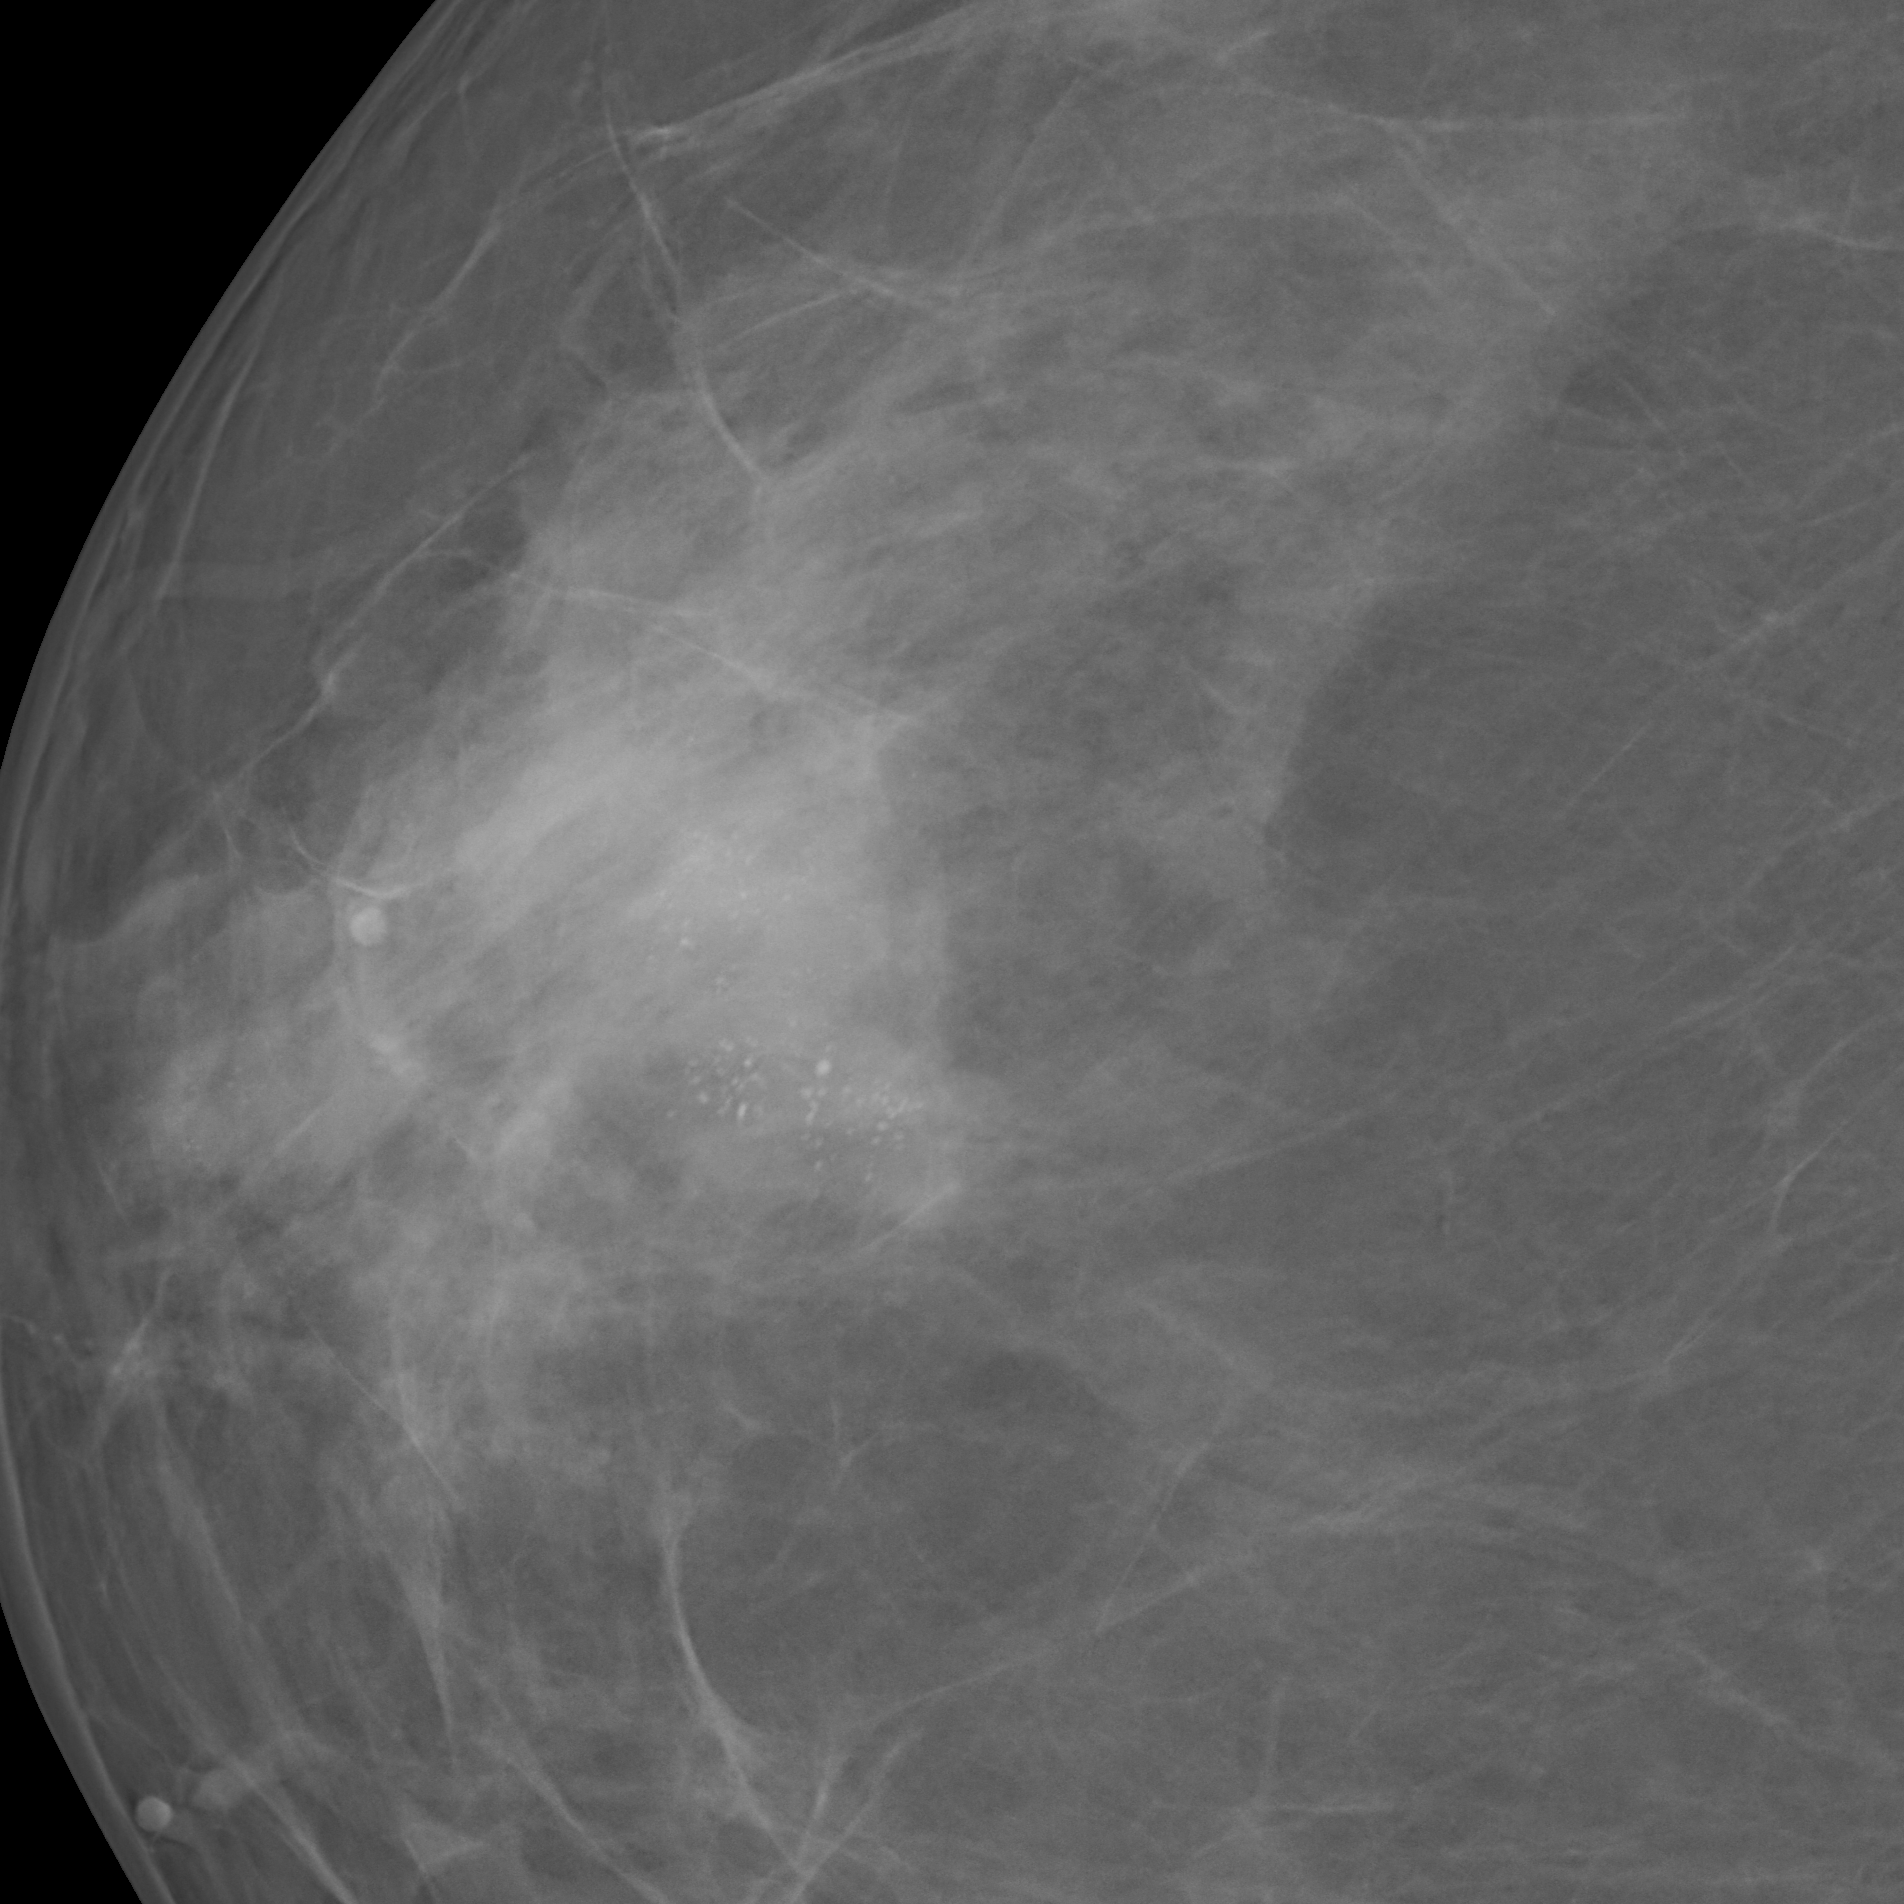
Cropped detail of a digital mammogram.
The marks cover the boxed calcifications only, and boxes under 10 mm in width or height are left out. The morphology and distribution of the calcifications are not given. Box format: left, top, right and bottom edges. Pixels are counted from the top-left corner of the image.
The radiologists marked calcifications: (left=136, top=640, right=993, bottom=1190).